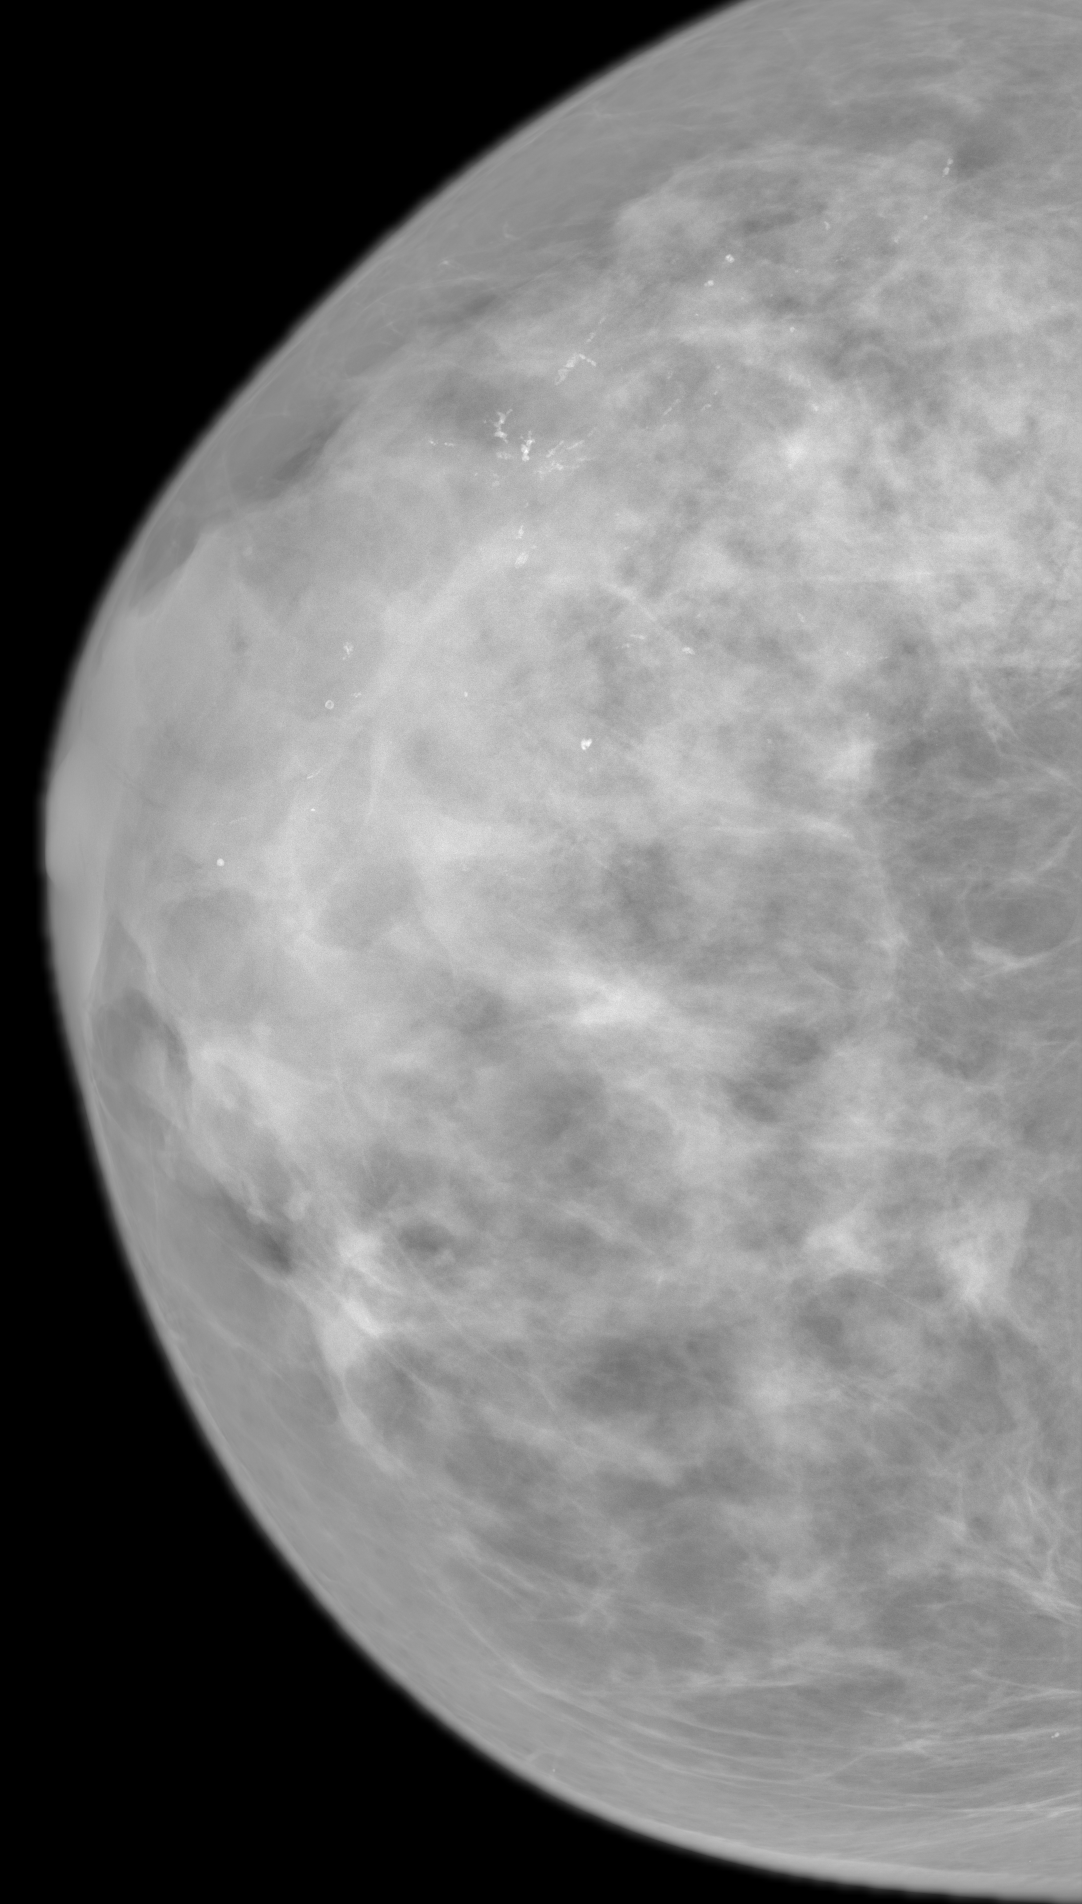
Part of a mammogram, cropped from the full view.
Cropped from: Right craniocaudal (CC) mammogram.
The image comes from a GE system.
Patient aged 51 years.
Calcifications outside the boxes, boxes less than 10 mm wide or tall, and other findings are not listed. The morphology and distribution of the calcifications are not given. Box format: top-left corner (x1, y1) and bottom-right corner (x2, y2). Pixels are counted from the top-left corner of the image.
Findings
In the image, one box marks microcalcifications, at {"x1": 196, "y1": 150, "x2": 973, "y2": 854}.